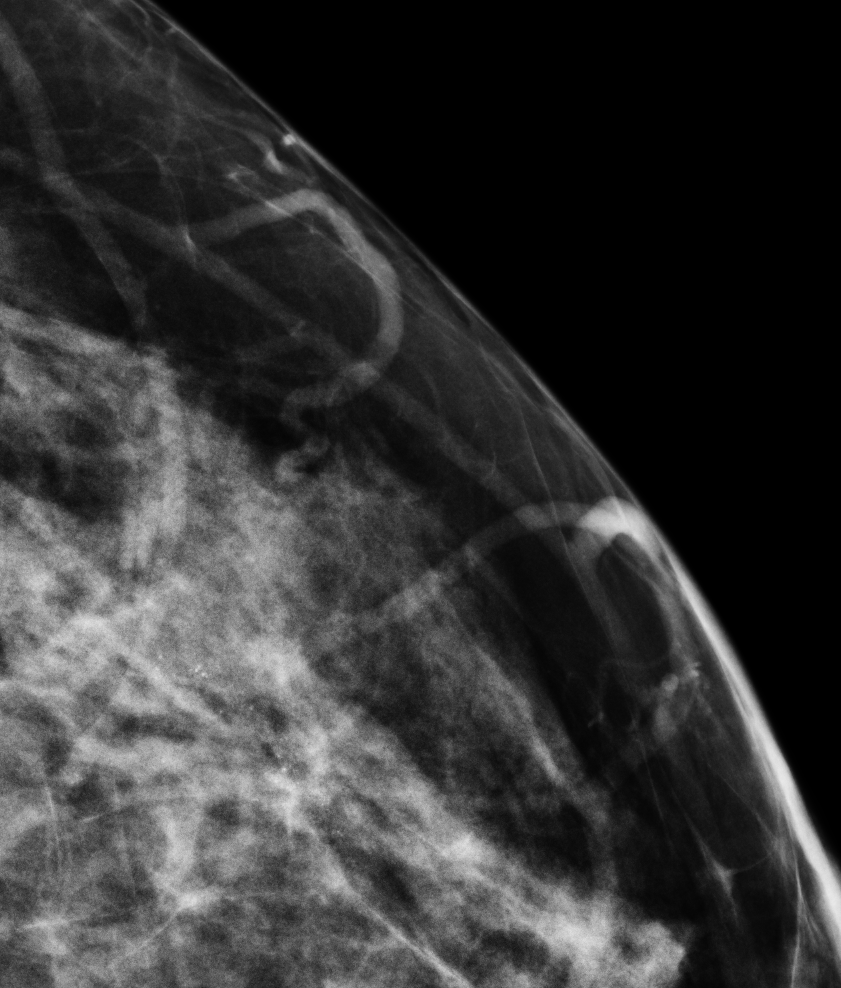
This image is cropped from a mammogram.
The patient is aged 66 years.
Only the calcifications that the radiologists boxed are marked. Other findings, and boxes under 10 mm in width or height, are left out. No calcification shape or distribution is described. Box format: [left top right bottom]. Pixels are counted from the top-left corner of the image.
Marked microcalcifications: [80 605 350 811]